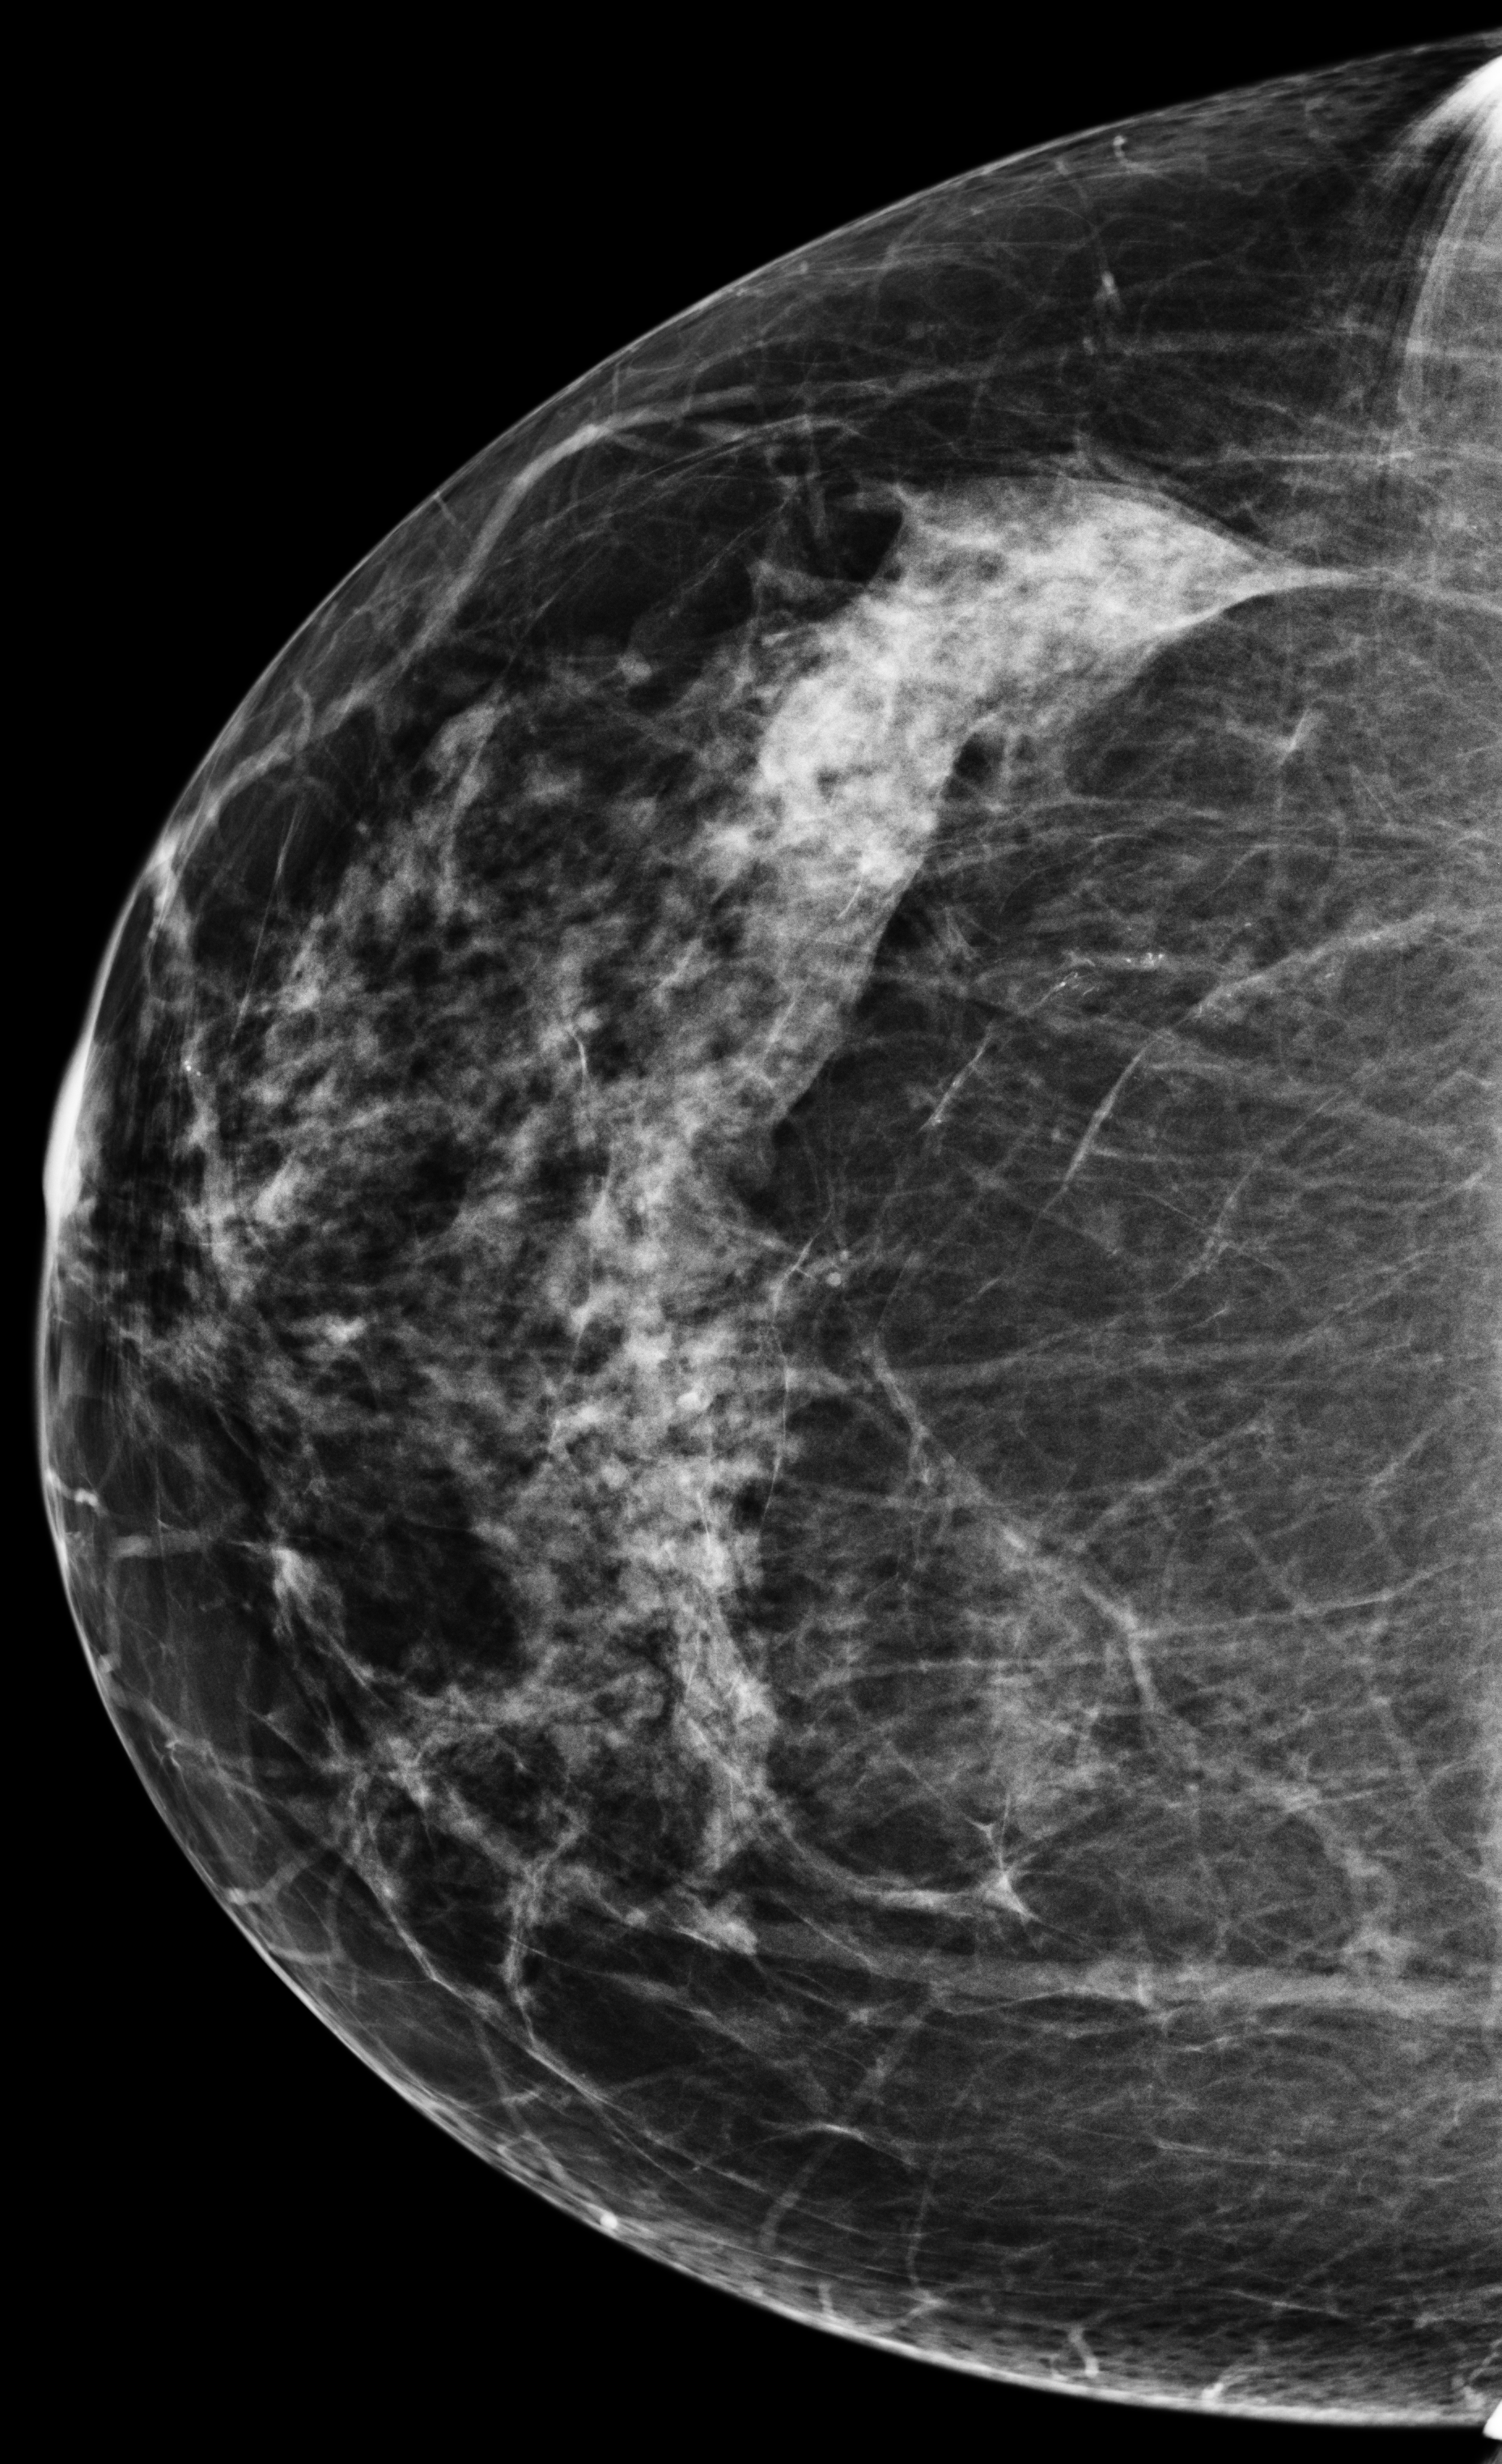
Digital mammography, right breast, craniocaudal projection.
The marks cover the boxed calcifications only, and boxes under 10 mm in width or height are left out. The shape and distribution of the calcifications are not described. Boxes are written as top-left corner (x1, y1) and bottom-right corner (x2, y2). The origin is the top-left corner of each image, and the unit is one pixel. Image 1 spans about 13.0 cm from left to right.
The radiologists marked microcalcifications in image 1: (x1=1014, y1=897, x2=1415, y2=1053).
Size of the box: about 35 x 14 mm (width x height).
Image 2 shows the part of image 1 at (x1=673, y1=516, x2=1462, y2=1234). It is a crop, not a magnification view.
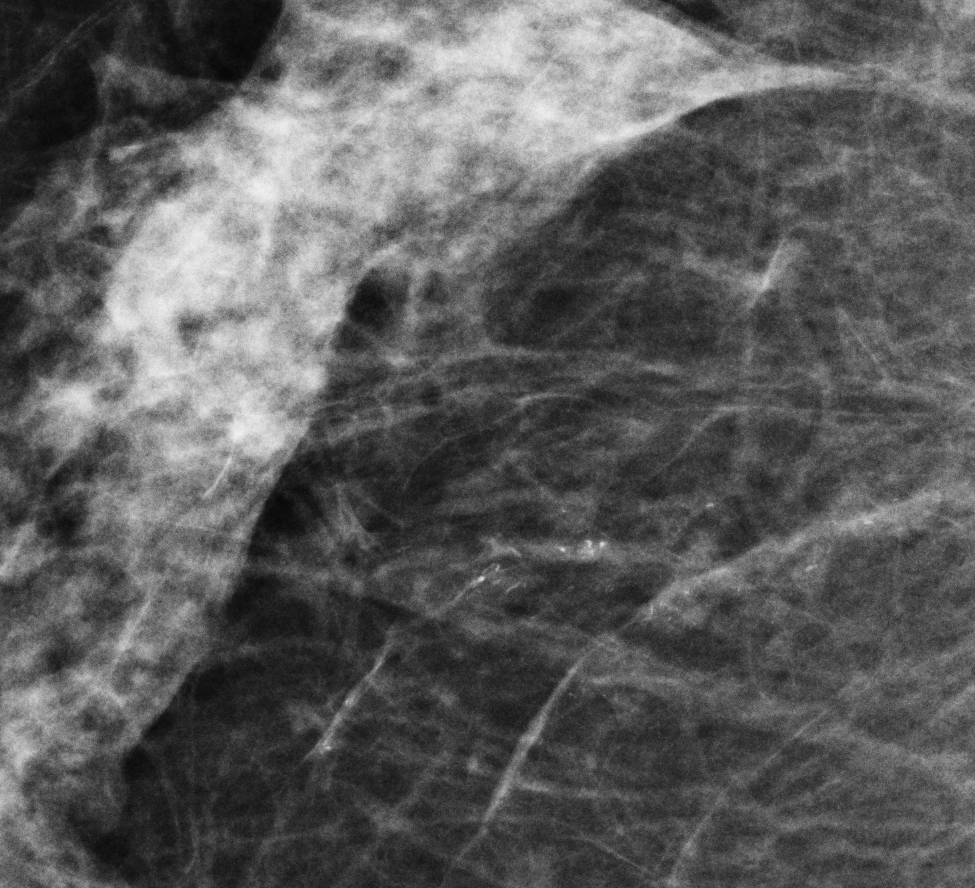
Microcalcifications are marked in image 2 (one box): (x1=421, y1=471, x2=916, y2=664).